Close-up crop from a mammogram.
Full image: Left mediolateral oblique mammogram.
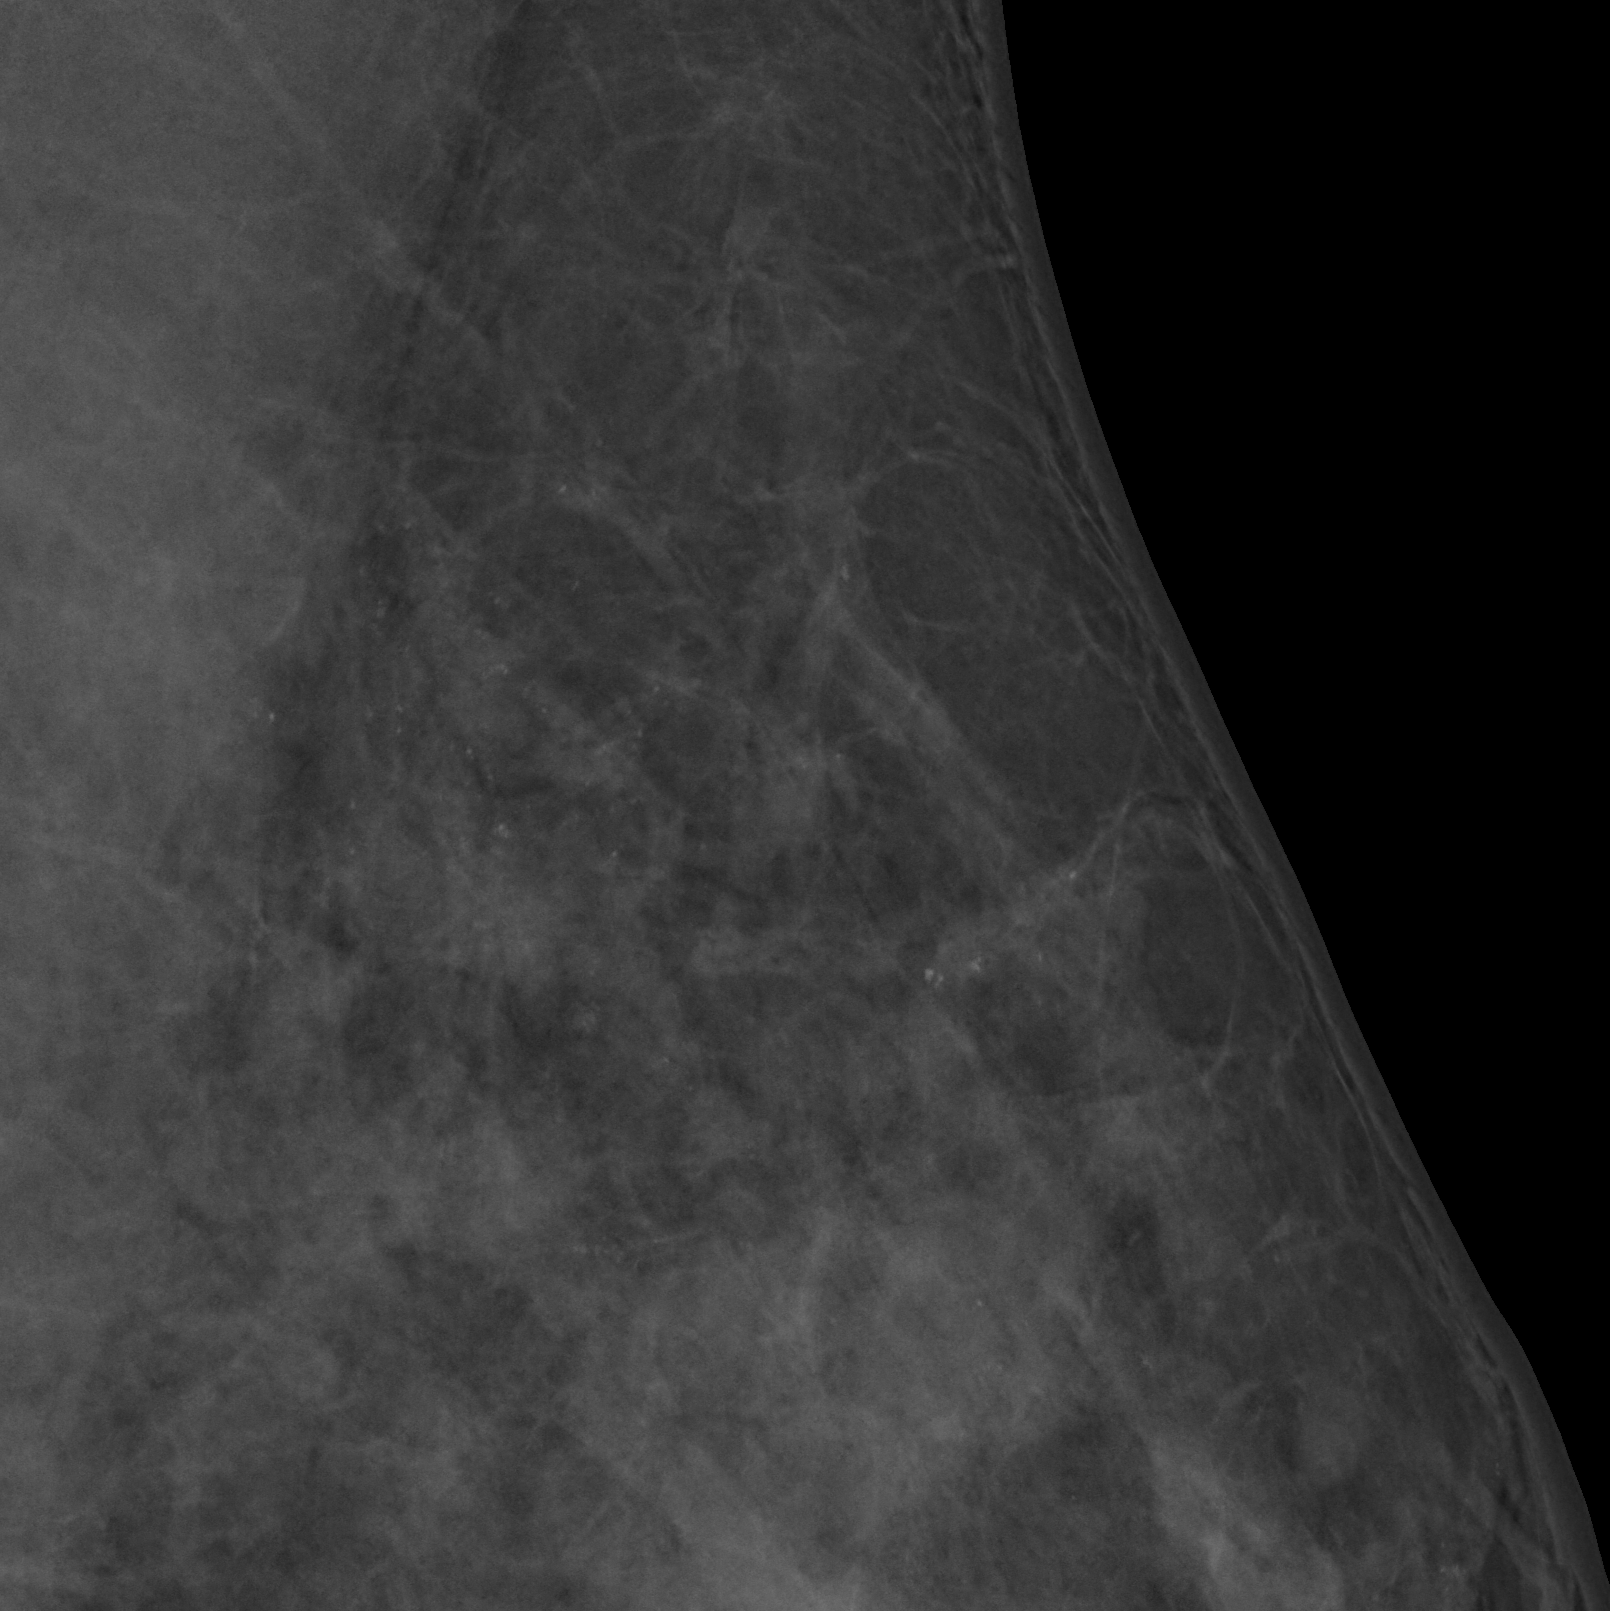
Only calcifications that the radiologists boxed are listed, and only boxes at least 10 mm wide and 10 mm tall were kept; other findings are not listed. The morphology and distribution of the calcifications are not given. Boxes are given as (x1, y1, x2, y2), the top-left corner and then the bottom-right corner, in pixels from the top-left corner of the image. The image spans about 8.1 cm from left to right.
In the image, one box marks microcalcifications, at (351, 562, 646, 1004).
Size of the box: about 15 x 22 mm (width x height).